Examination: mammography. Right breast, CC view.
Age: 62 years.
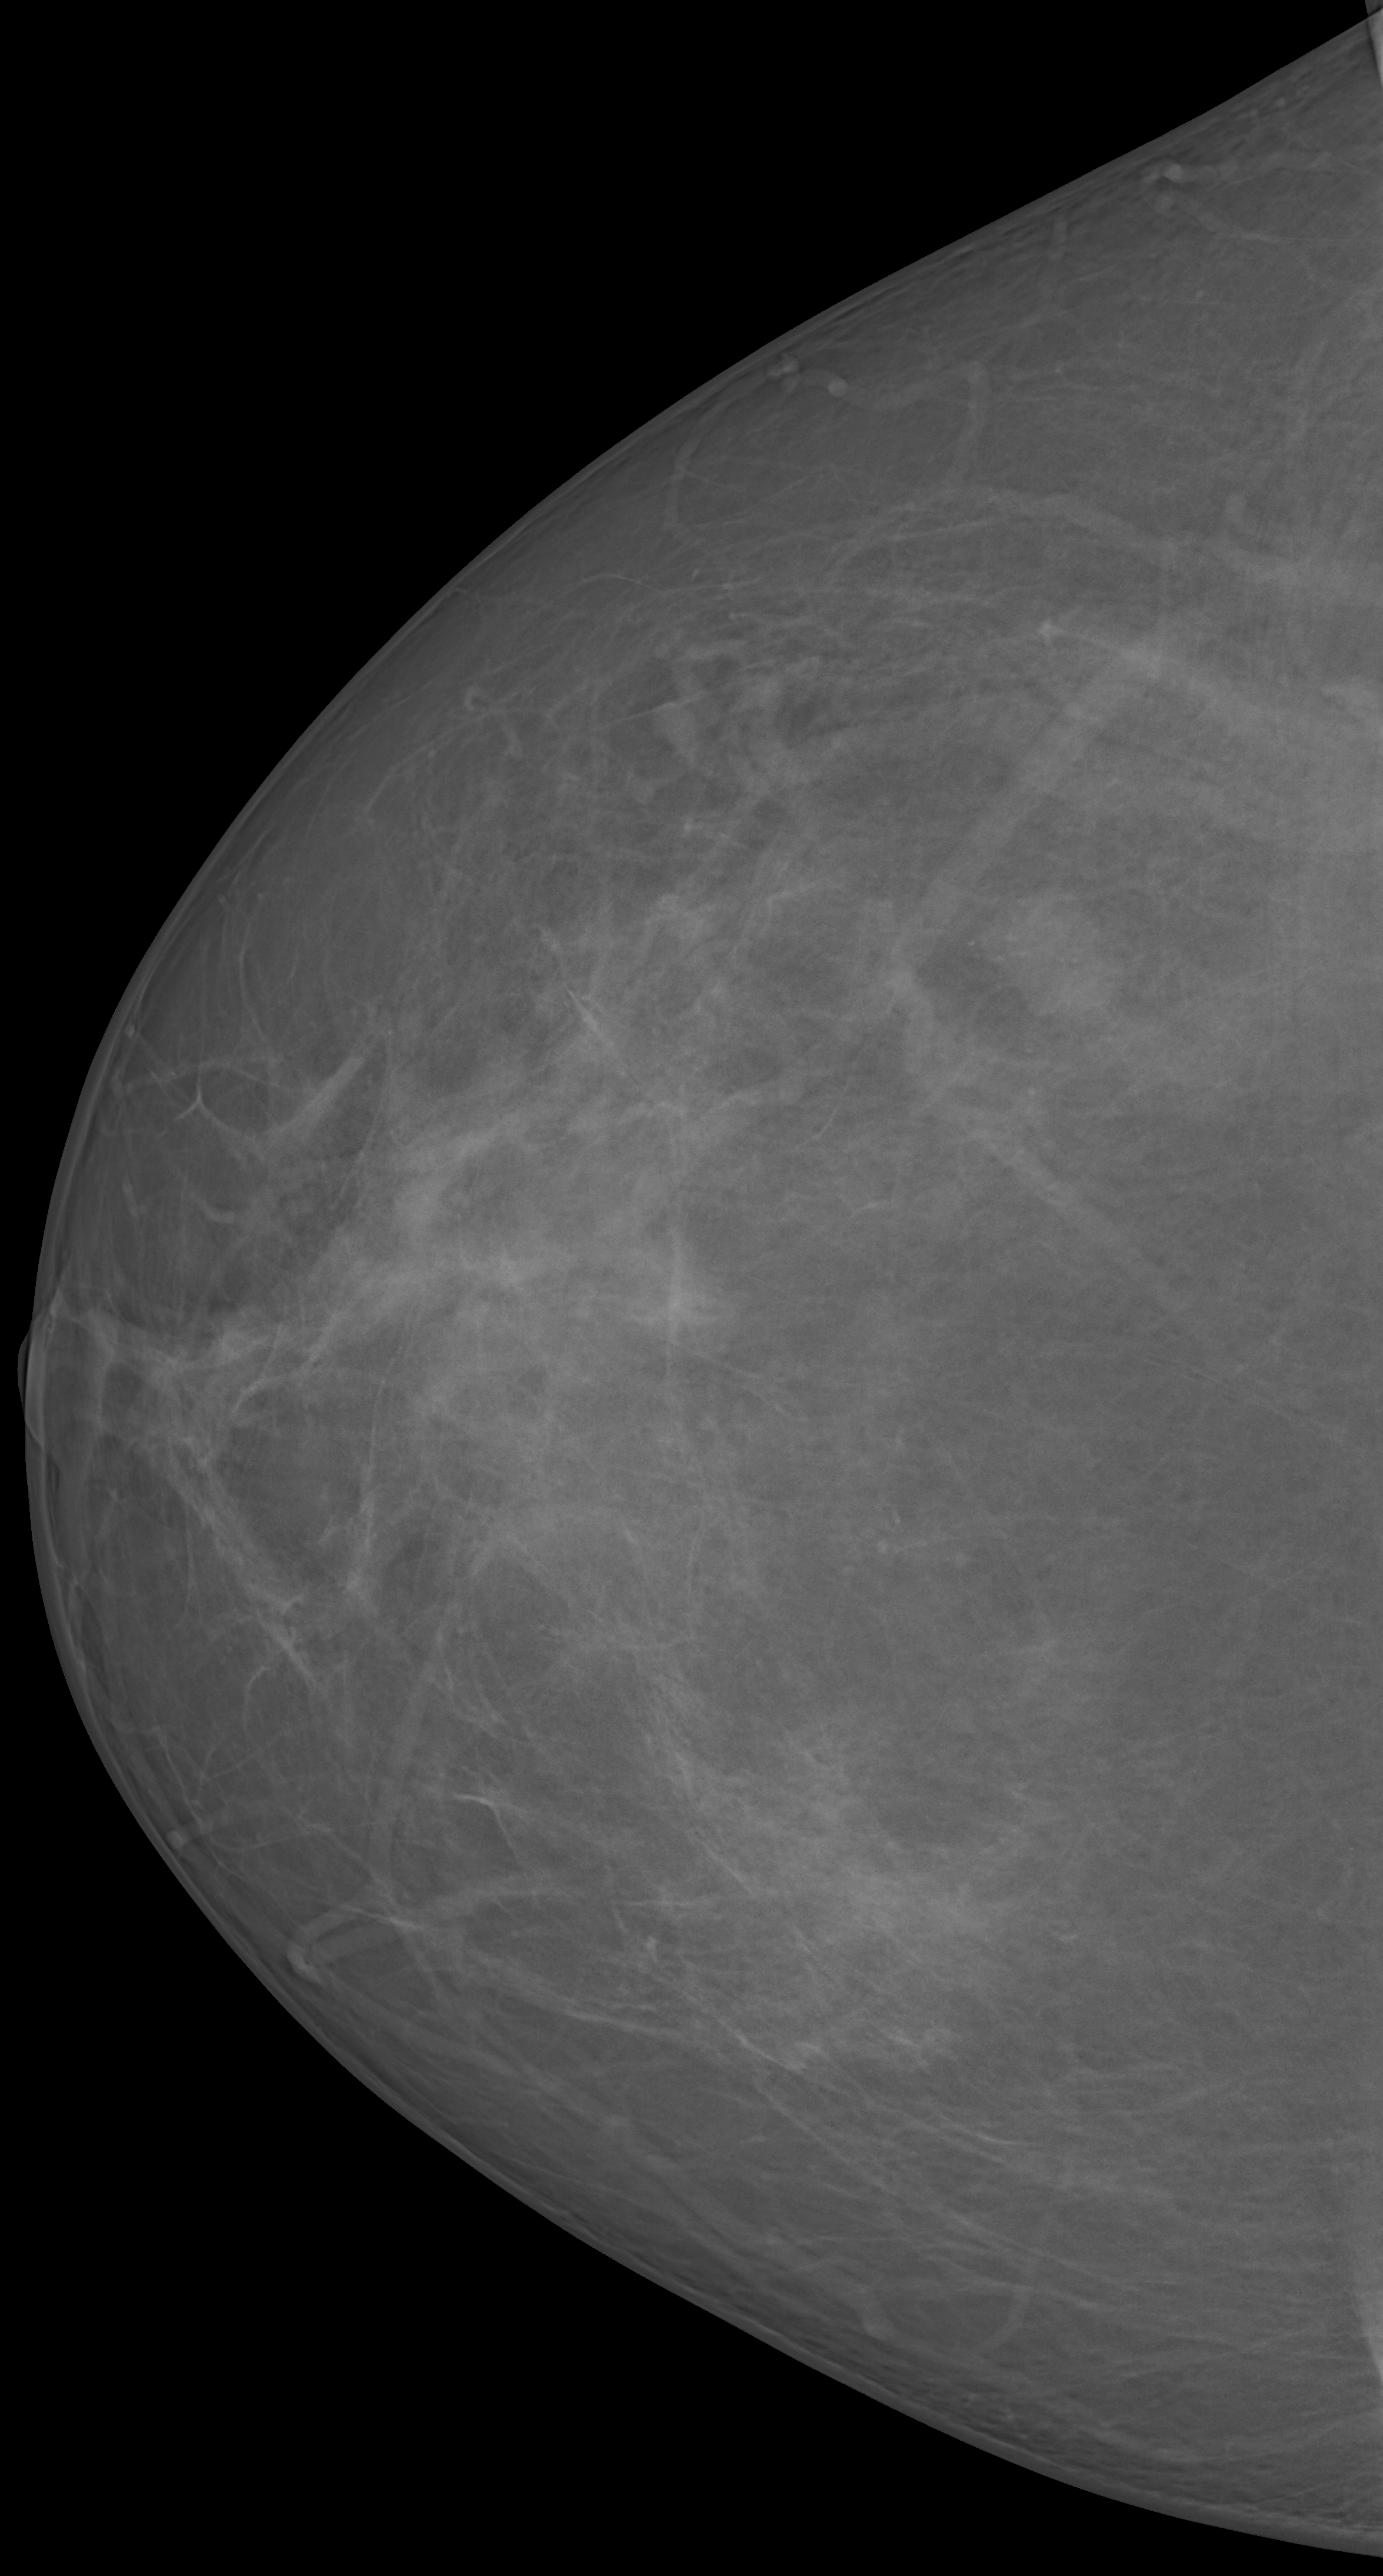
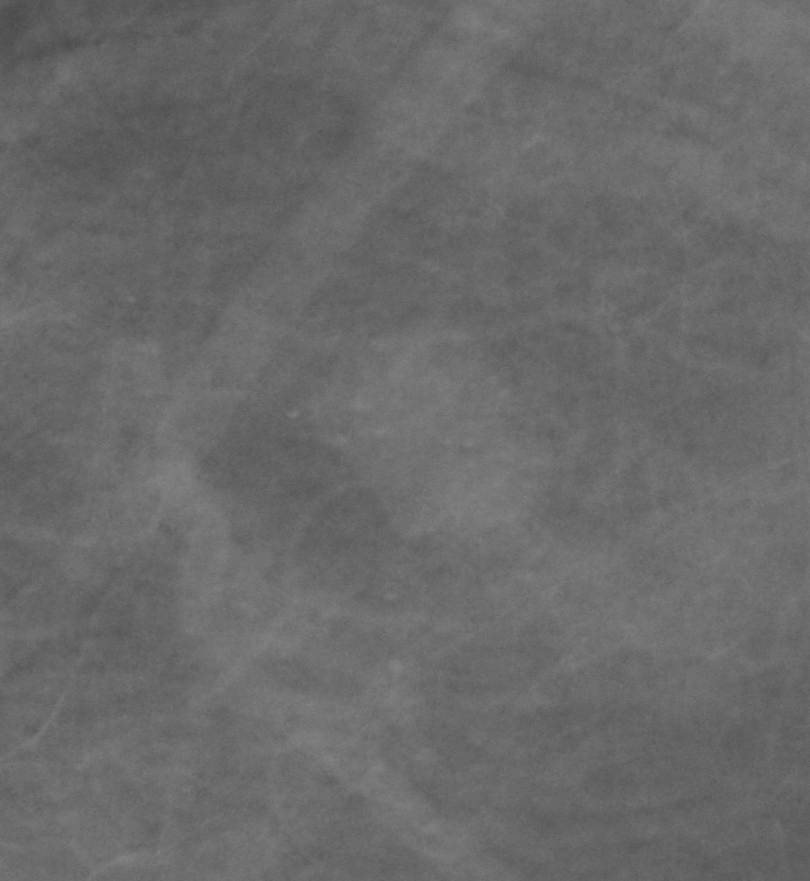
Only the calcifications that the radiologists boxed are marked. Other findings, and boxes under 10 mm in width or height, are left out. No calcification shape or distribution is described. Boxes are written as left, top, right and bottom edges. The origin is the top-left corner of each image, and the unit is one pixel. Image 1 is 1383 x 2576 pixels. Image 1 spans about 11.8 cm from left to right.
In image 1, one box marks calcifications, at {"left": 965, "top": 879, "right": 1128, "bottom": 1029}.
Size of the box: about 14 x 13 mm (width x height).
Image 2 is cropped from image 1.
In image 2, one box marks calcifications, at {"left": 283, "top": 305, "right": 559, "bottom": 560}.